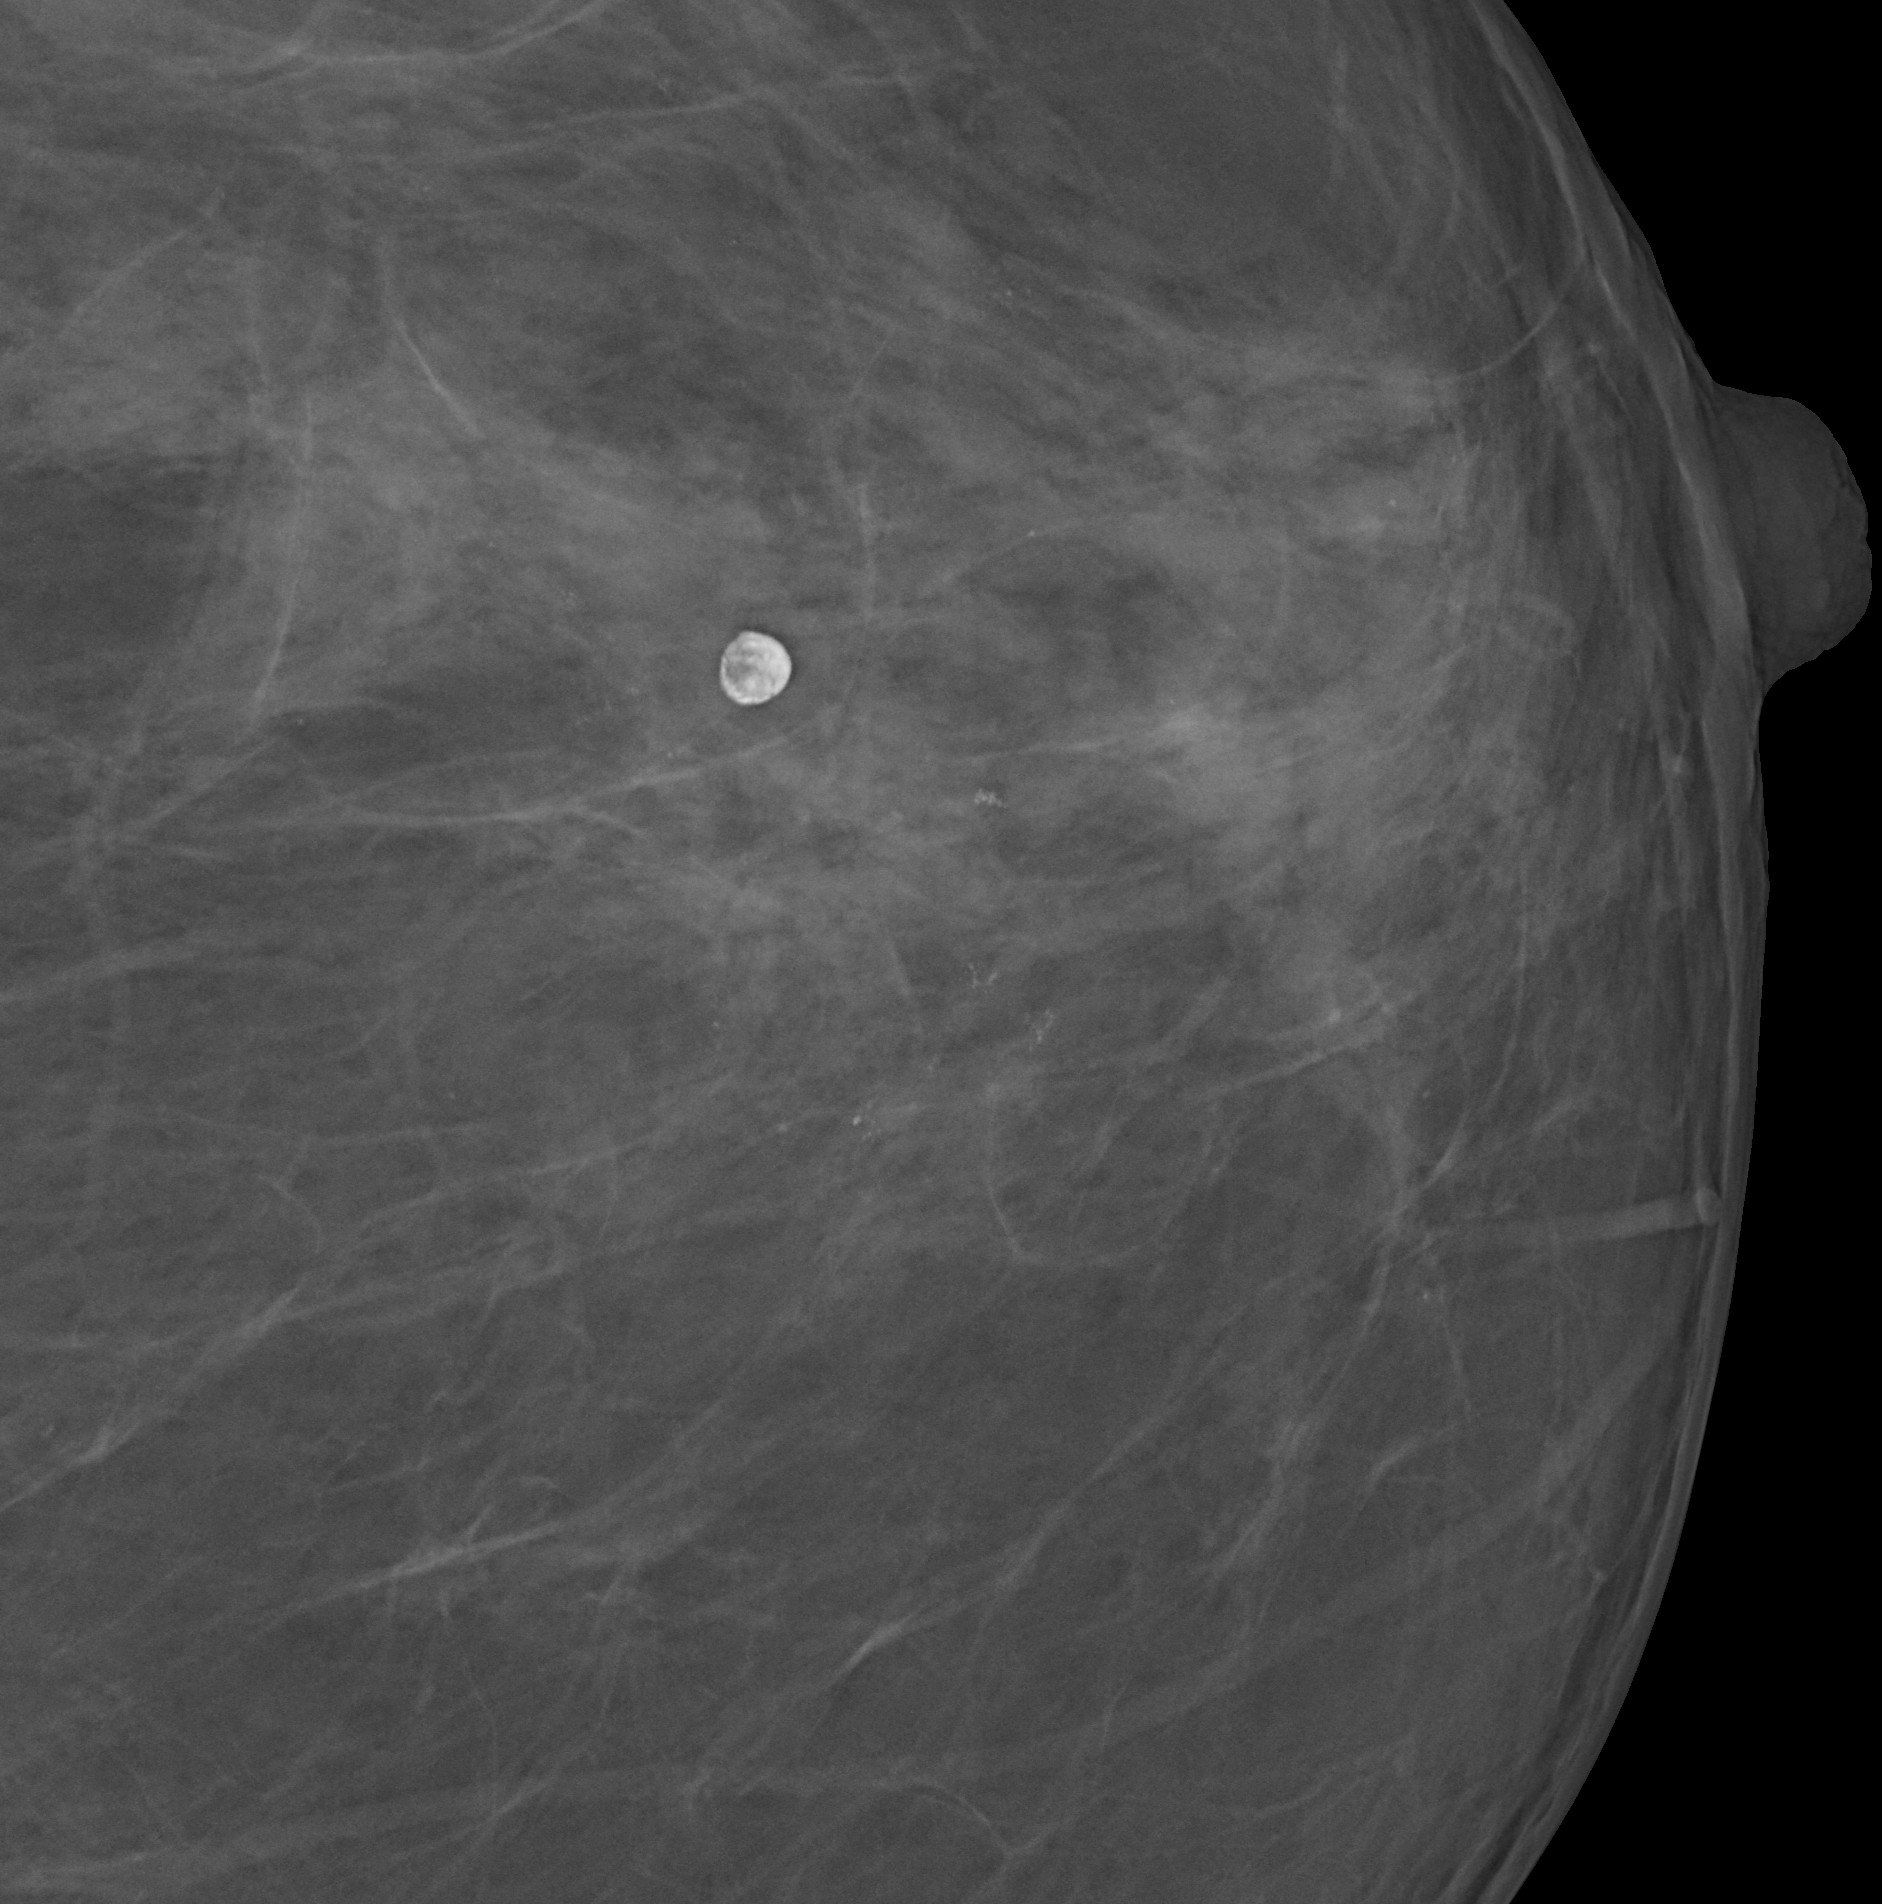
Close-up crop from a mammogram.
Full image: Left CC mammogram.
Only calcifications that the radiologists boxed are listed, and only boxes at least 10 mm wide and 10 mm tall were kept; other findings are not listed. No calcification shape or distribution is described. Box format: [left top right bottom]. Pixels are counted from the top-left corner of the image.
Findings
In the image, one box marks calcifications, at [611 792 1252 1138].